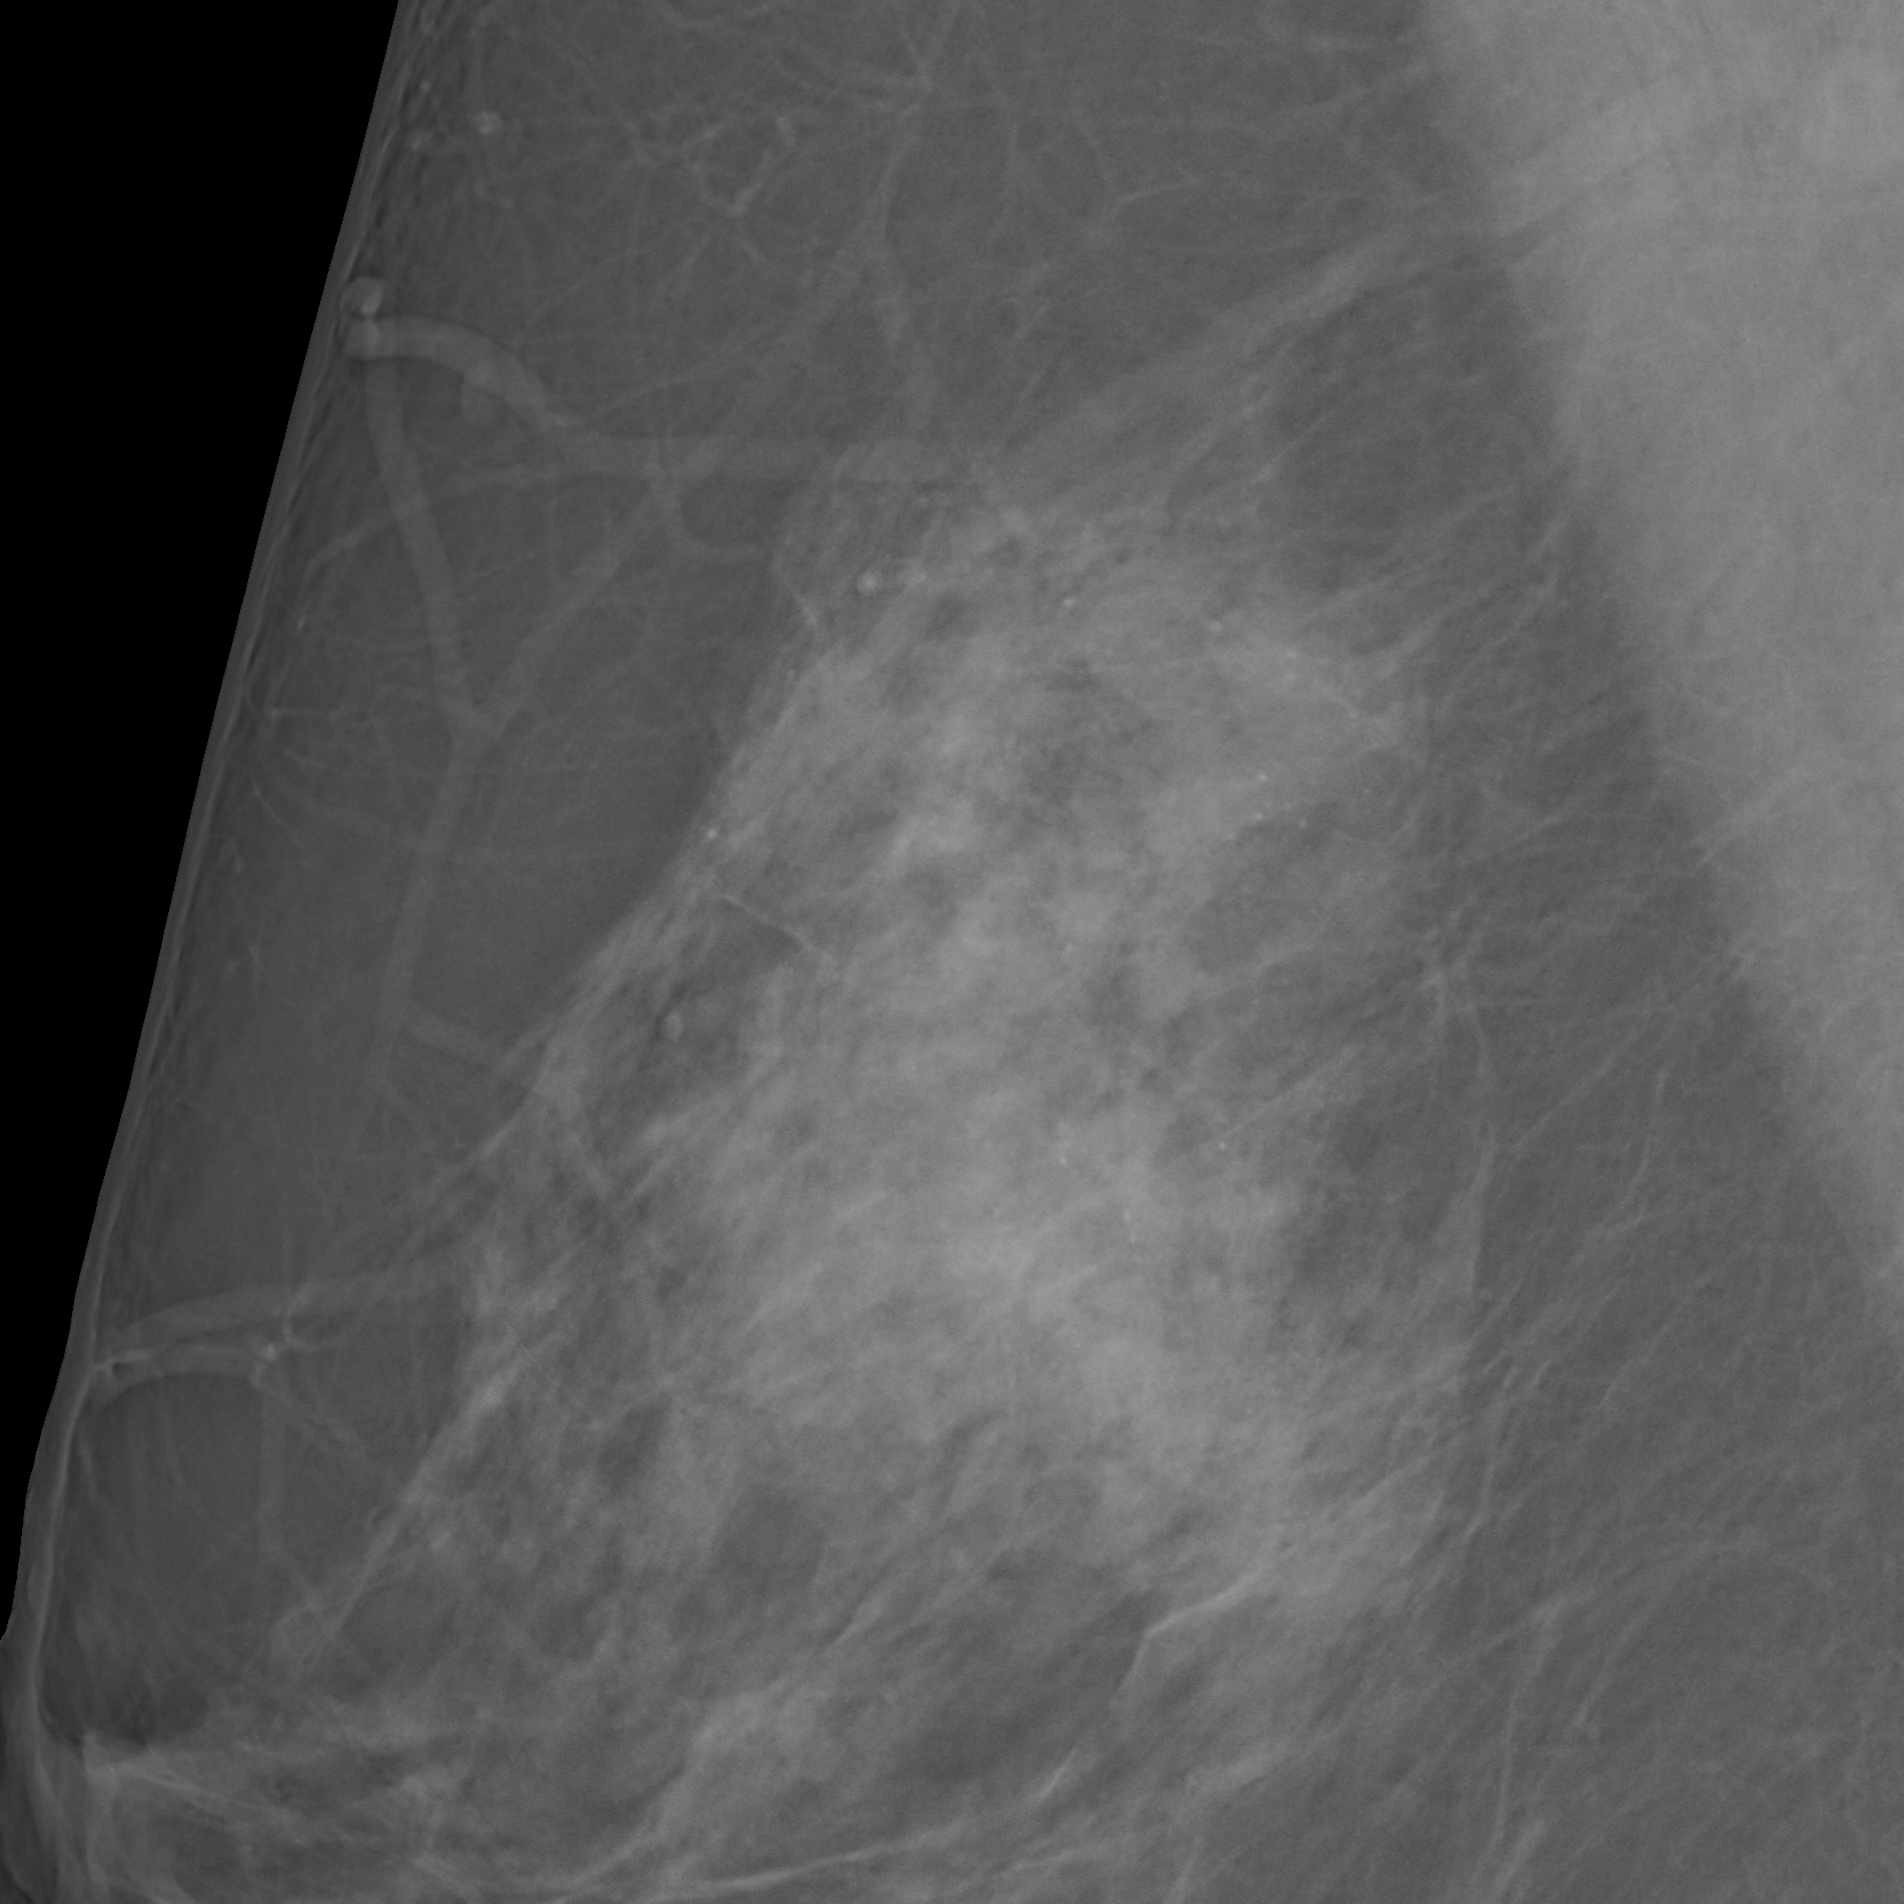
Part of a mammogram, cropped from the full view.
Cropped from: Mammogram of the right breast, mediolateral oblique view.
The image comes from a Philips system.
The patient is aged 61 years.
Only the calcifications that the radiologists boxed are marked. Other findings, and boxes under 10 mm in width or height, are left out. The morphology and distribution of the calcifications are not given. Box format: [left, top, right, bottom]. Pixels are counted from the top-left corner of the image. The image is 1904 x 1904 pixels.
{"finding": "calcifications", "boxes": [[674, 536, 1451, 1630]]}